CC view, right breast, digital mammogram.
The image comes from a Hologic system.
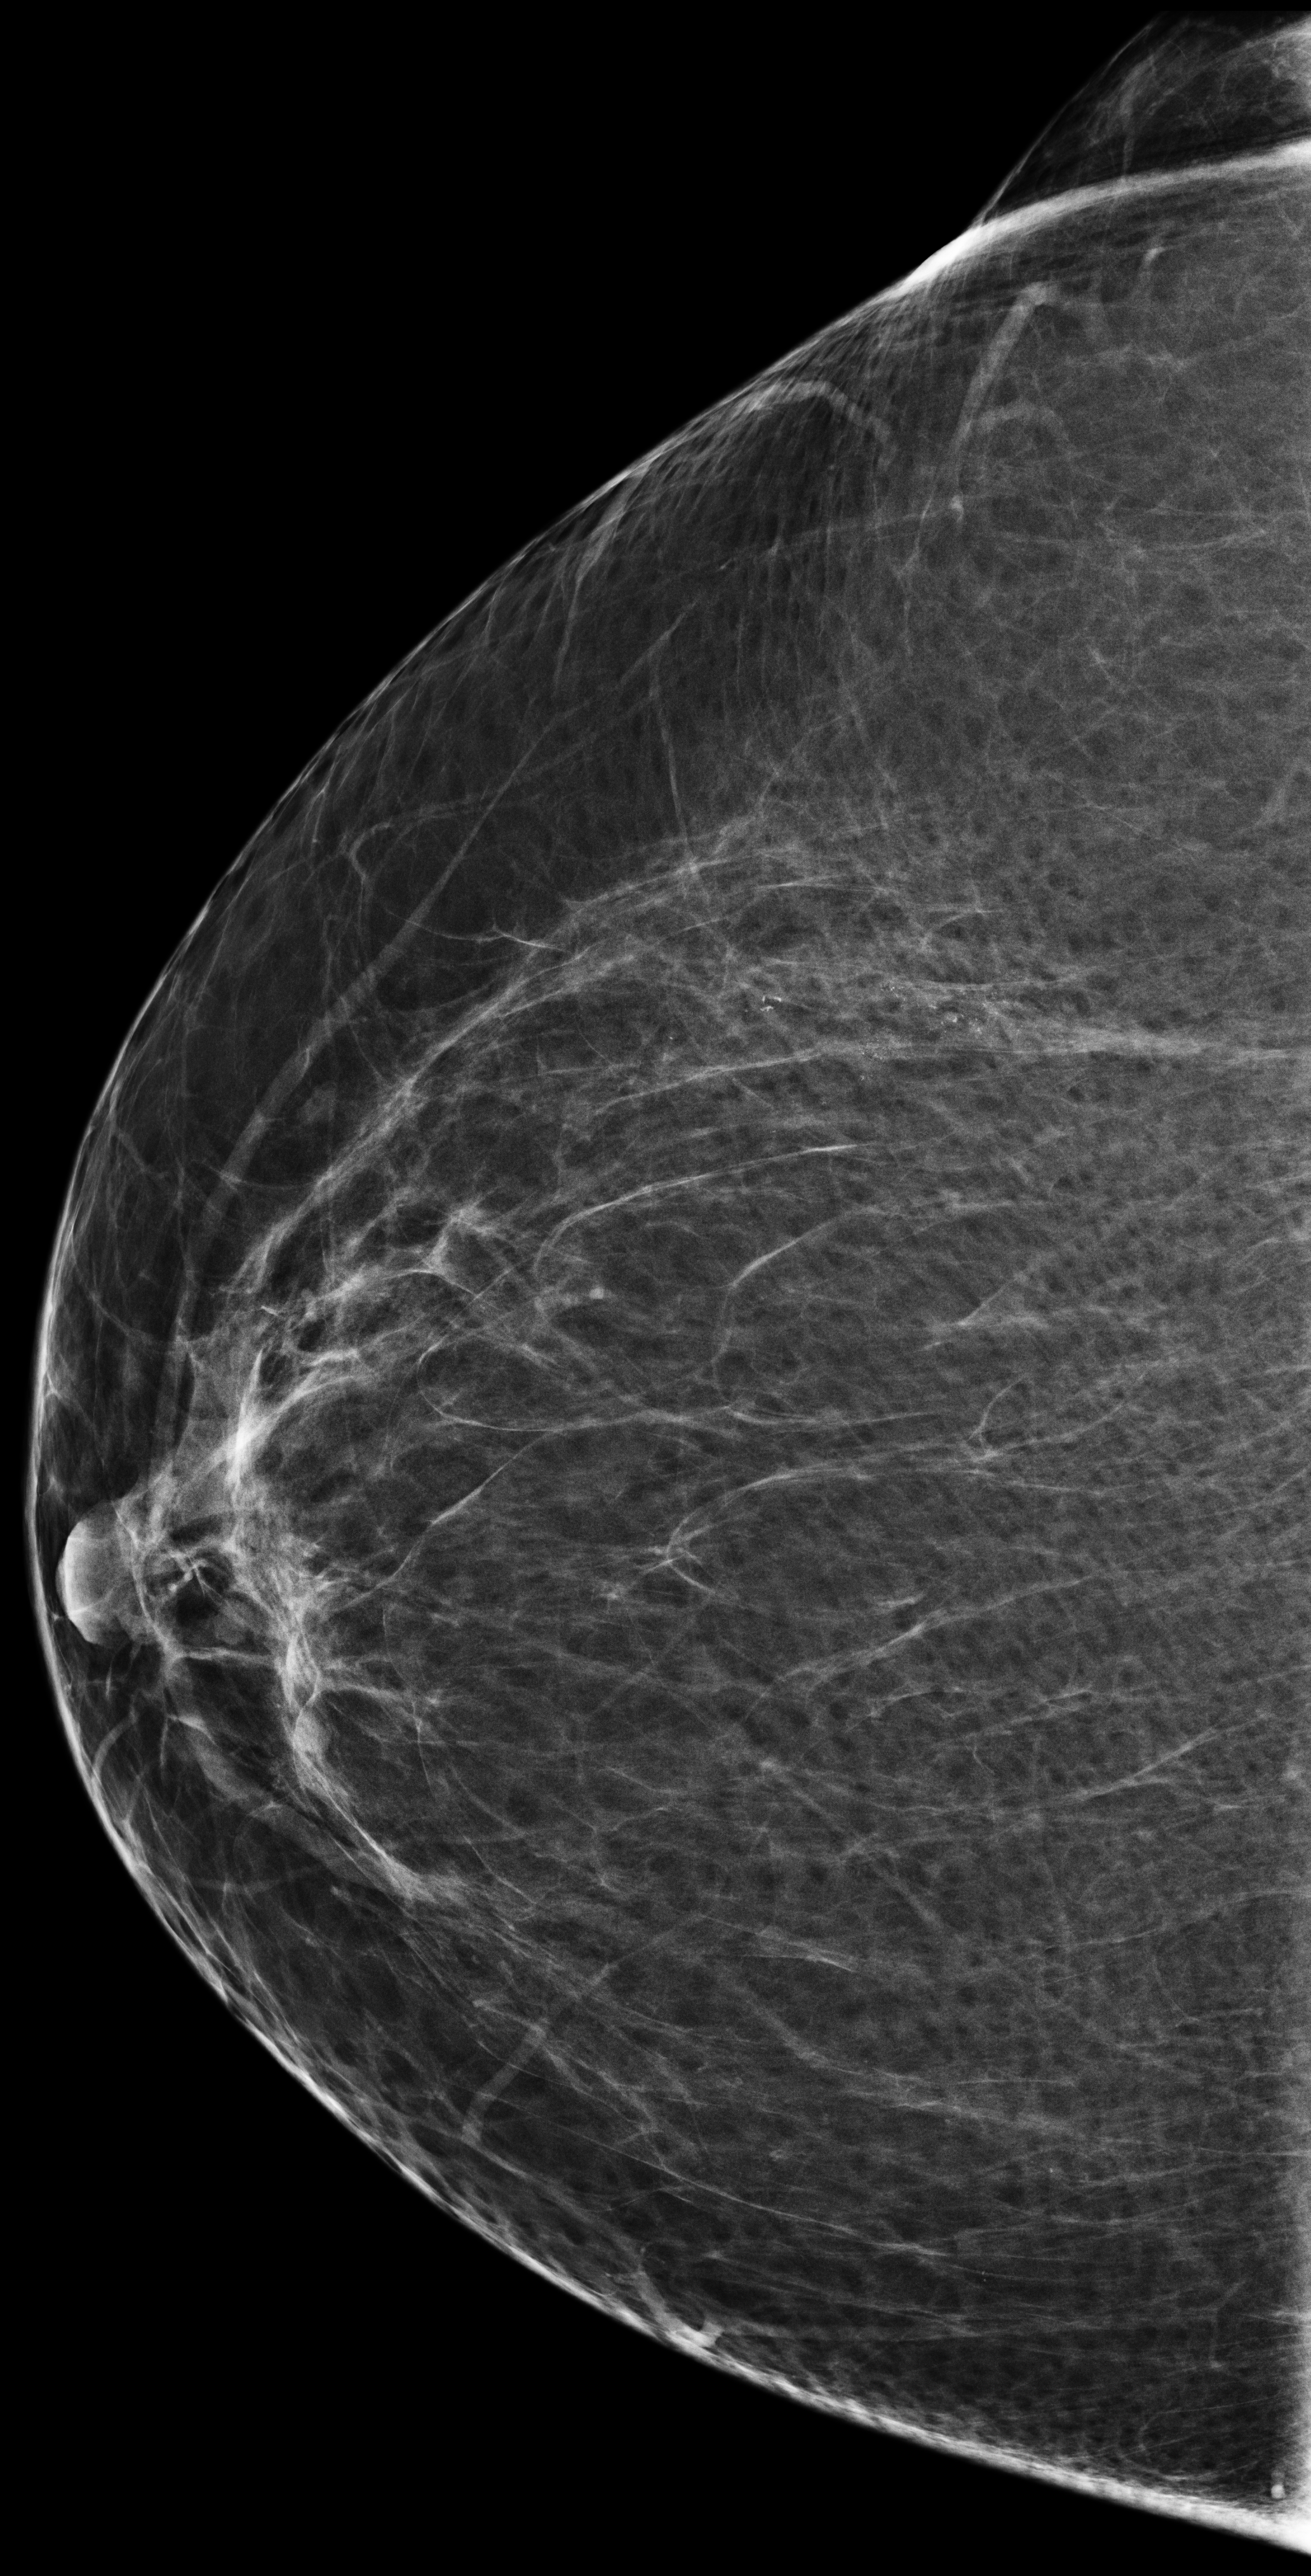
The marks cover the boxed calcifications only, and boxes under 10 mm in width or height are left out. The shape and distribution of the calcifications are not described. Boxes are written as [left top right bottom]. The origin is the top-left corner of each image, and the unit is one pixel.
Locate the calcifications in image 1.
In image 1, one box marks microcalcifications, at [733 970 998 1068].
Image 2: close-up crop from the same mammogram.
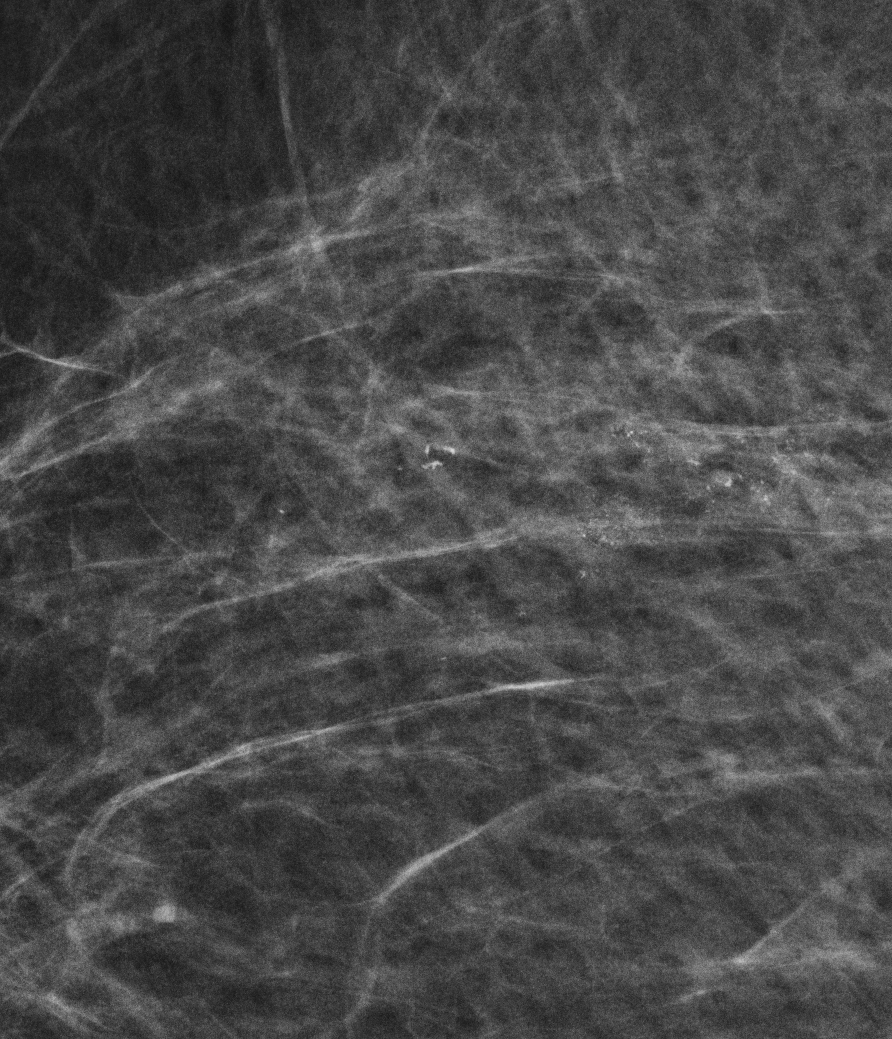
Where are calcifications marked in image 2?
Within this crop (image 2) the box around the marked calcifications lies at [379 404 796 559].